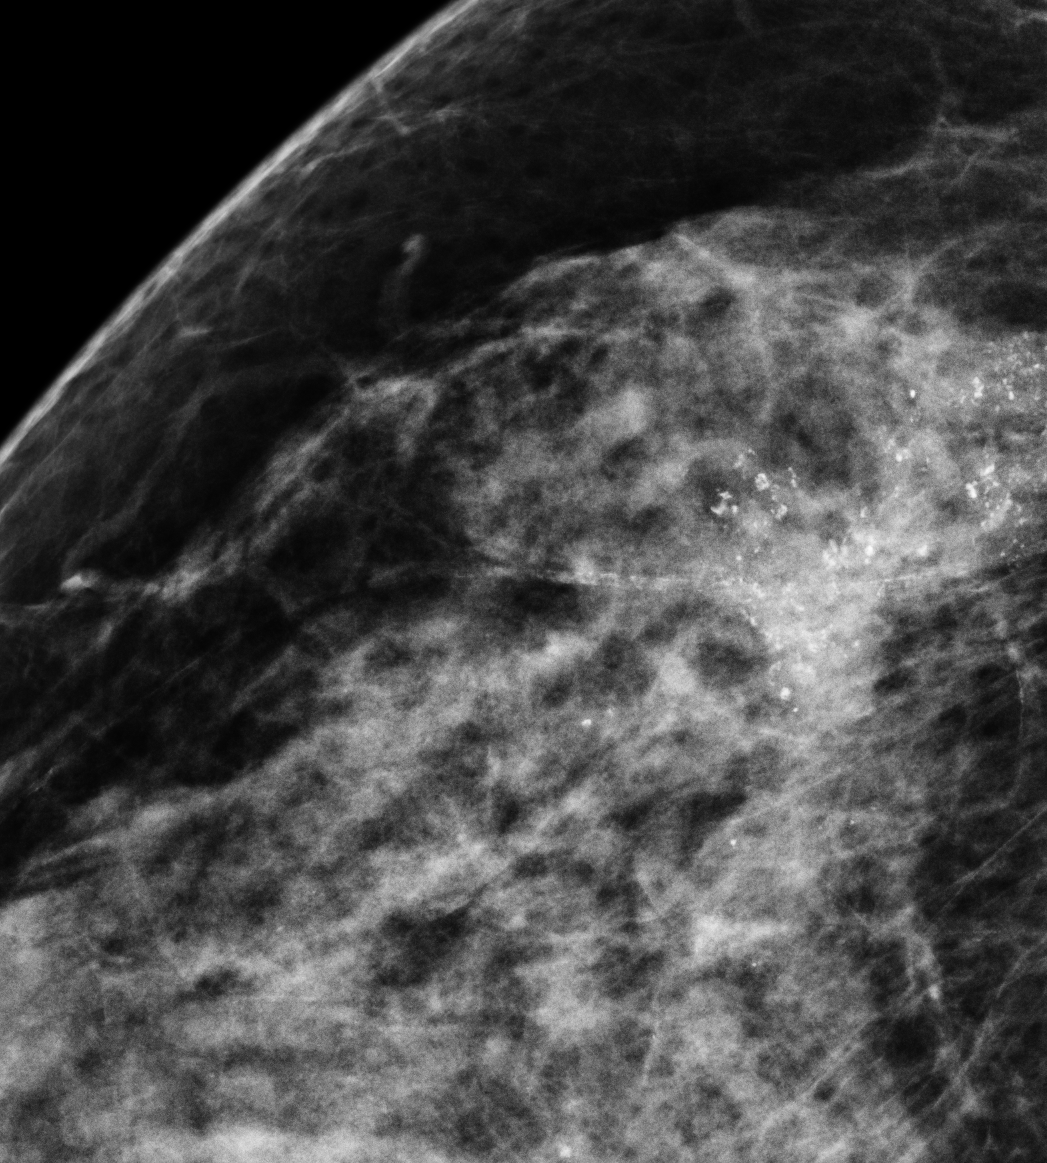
Cropped detail of a digital mammogram.
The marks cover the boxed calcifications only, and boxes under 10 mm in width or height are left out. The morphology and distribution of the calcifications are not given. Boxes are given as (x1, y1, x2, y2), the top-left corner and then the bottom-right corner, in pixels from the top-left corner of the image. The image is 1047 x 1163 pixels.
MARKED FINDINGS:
Calcifications are marked (one box): (706, 324, 1047, 734).